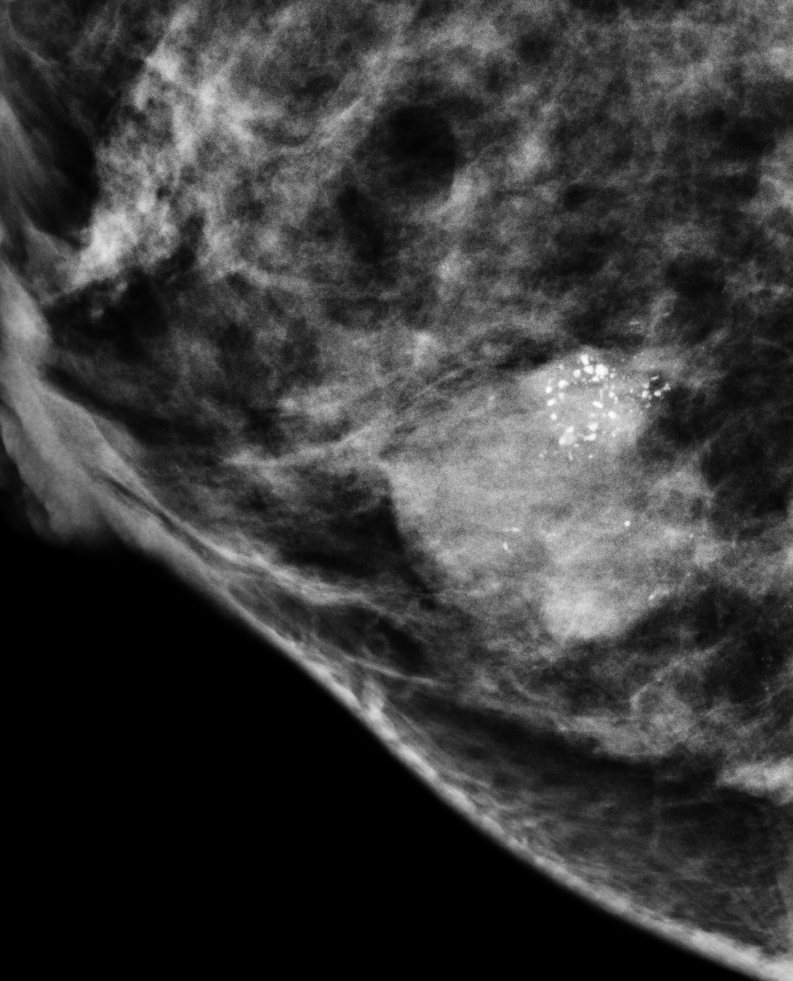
This image is cropped from a mammogram.
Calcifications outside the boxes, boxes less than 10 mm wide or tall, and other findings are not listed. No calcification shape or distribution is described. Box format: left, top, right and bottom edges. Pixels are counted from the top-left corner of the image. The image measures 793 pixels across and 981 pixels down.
The radiologists marked microcalcifications: {"left": 381, "top": 342, "right": 709, "bottom": 663}.